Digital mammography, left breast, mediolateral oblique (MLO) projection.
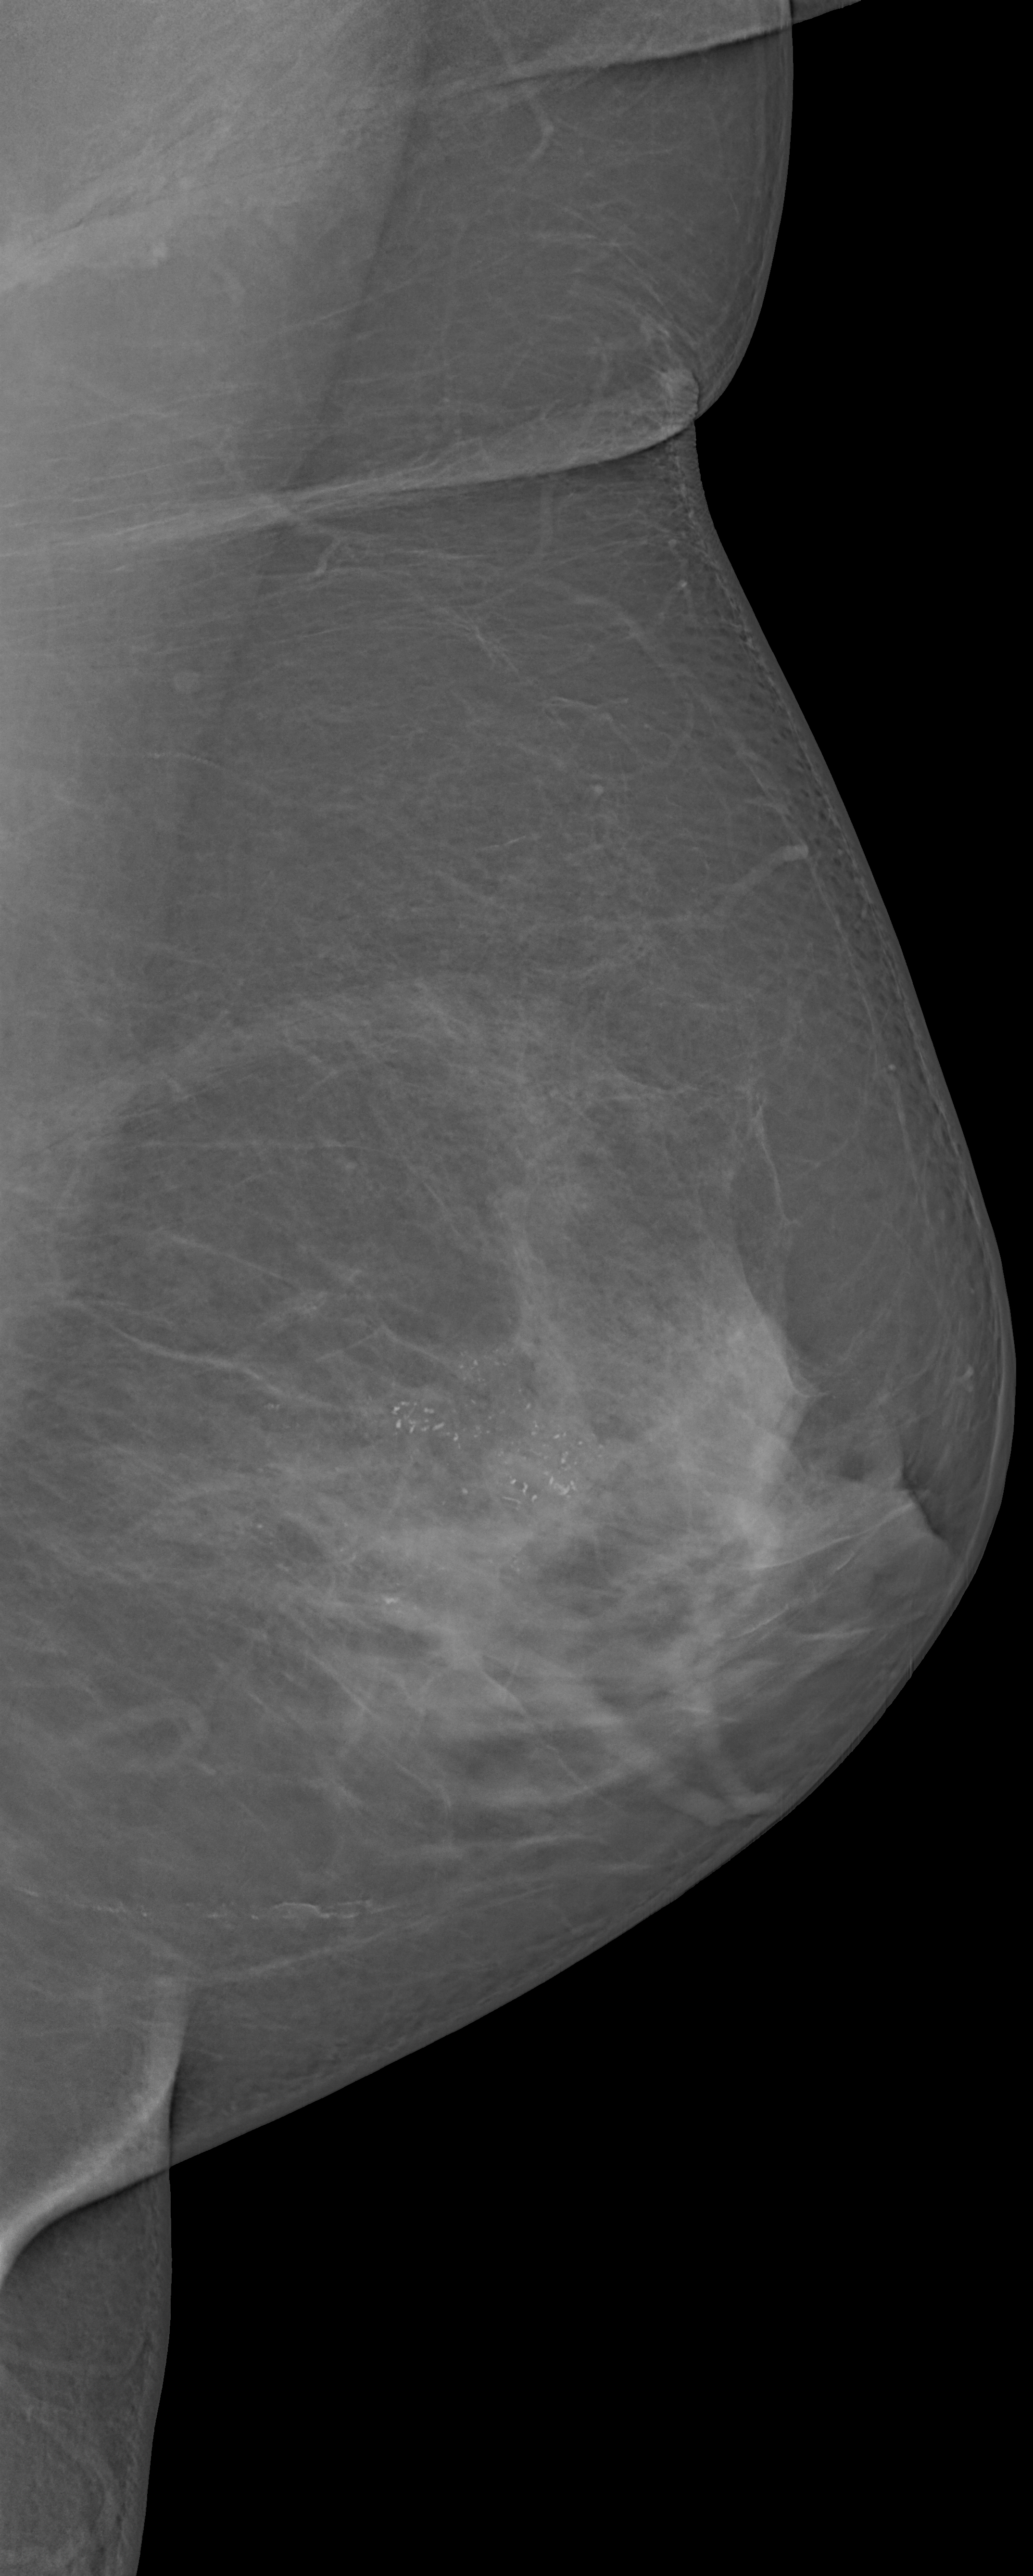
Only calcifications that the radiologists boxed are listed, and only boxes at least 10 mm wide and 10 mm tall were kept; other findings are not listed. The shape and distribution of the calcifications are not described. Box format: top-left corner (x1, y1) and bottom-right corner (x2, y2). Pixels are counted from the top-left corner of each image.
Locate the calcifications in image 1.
In image 1, one box marks calcifications, at {"x1": 225, "y1": 1286, "x2": 605, "y2": 1624}.
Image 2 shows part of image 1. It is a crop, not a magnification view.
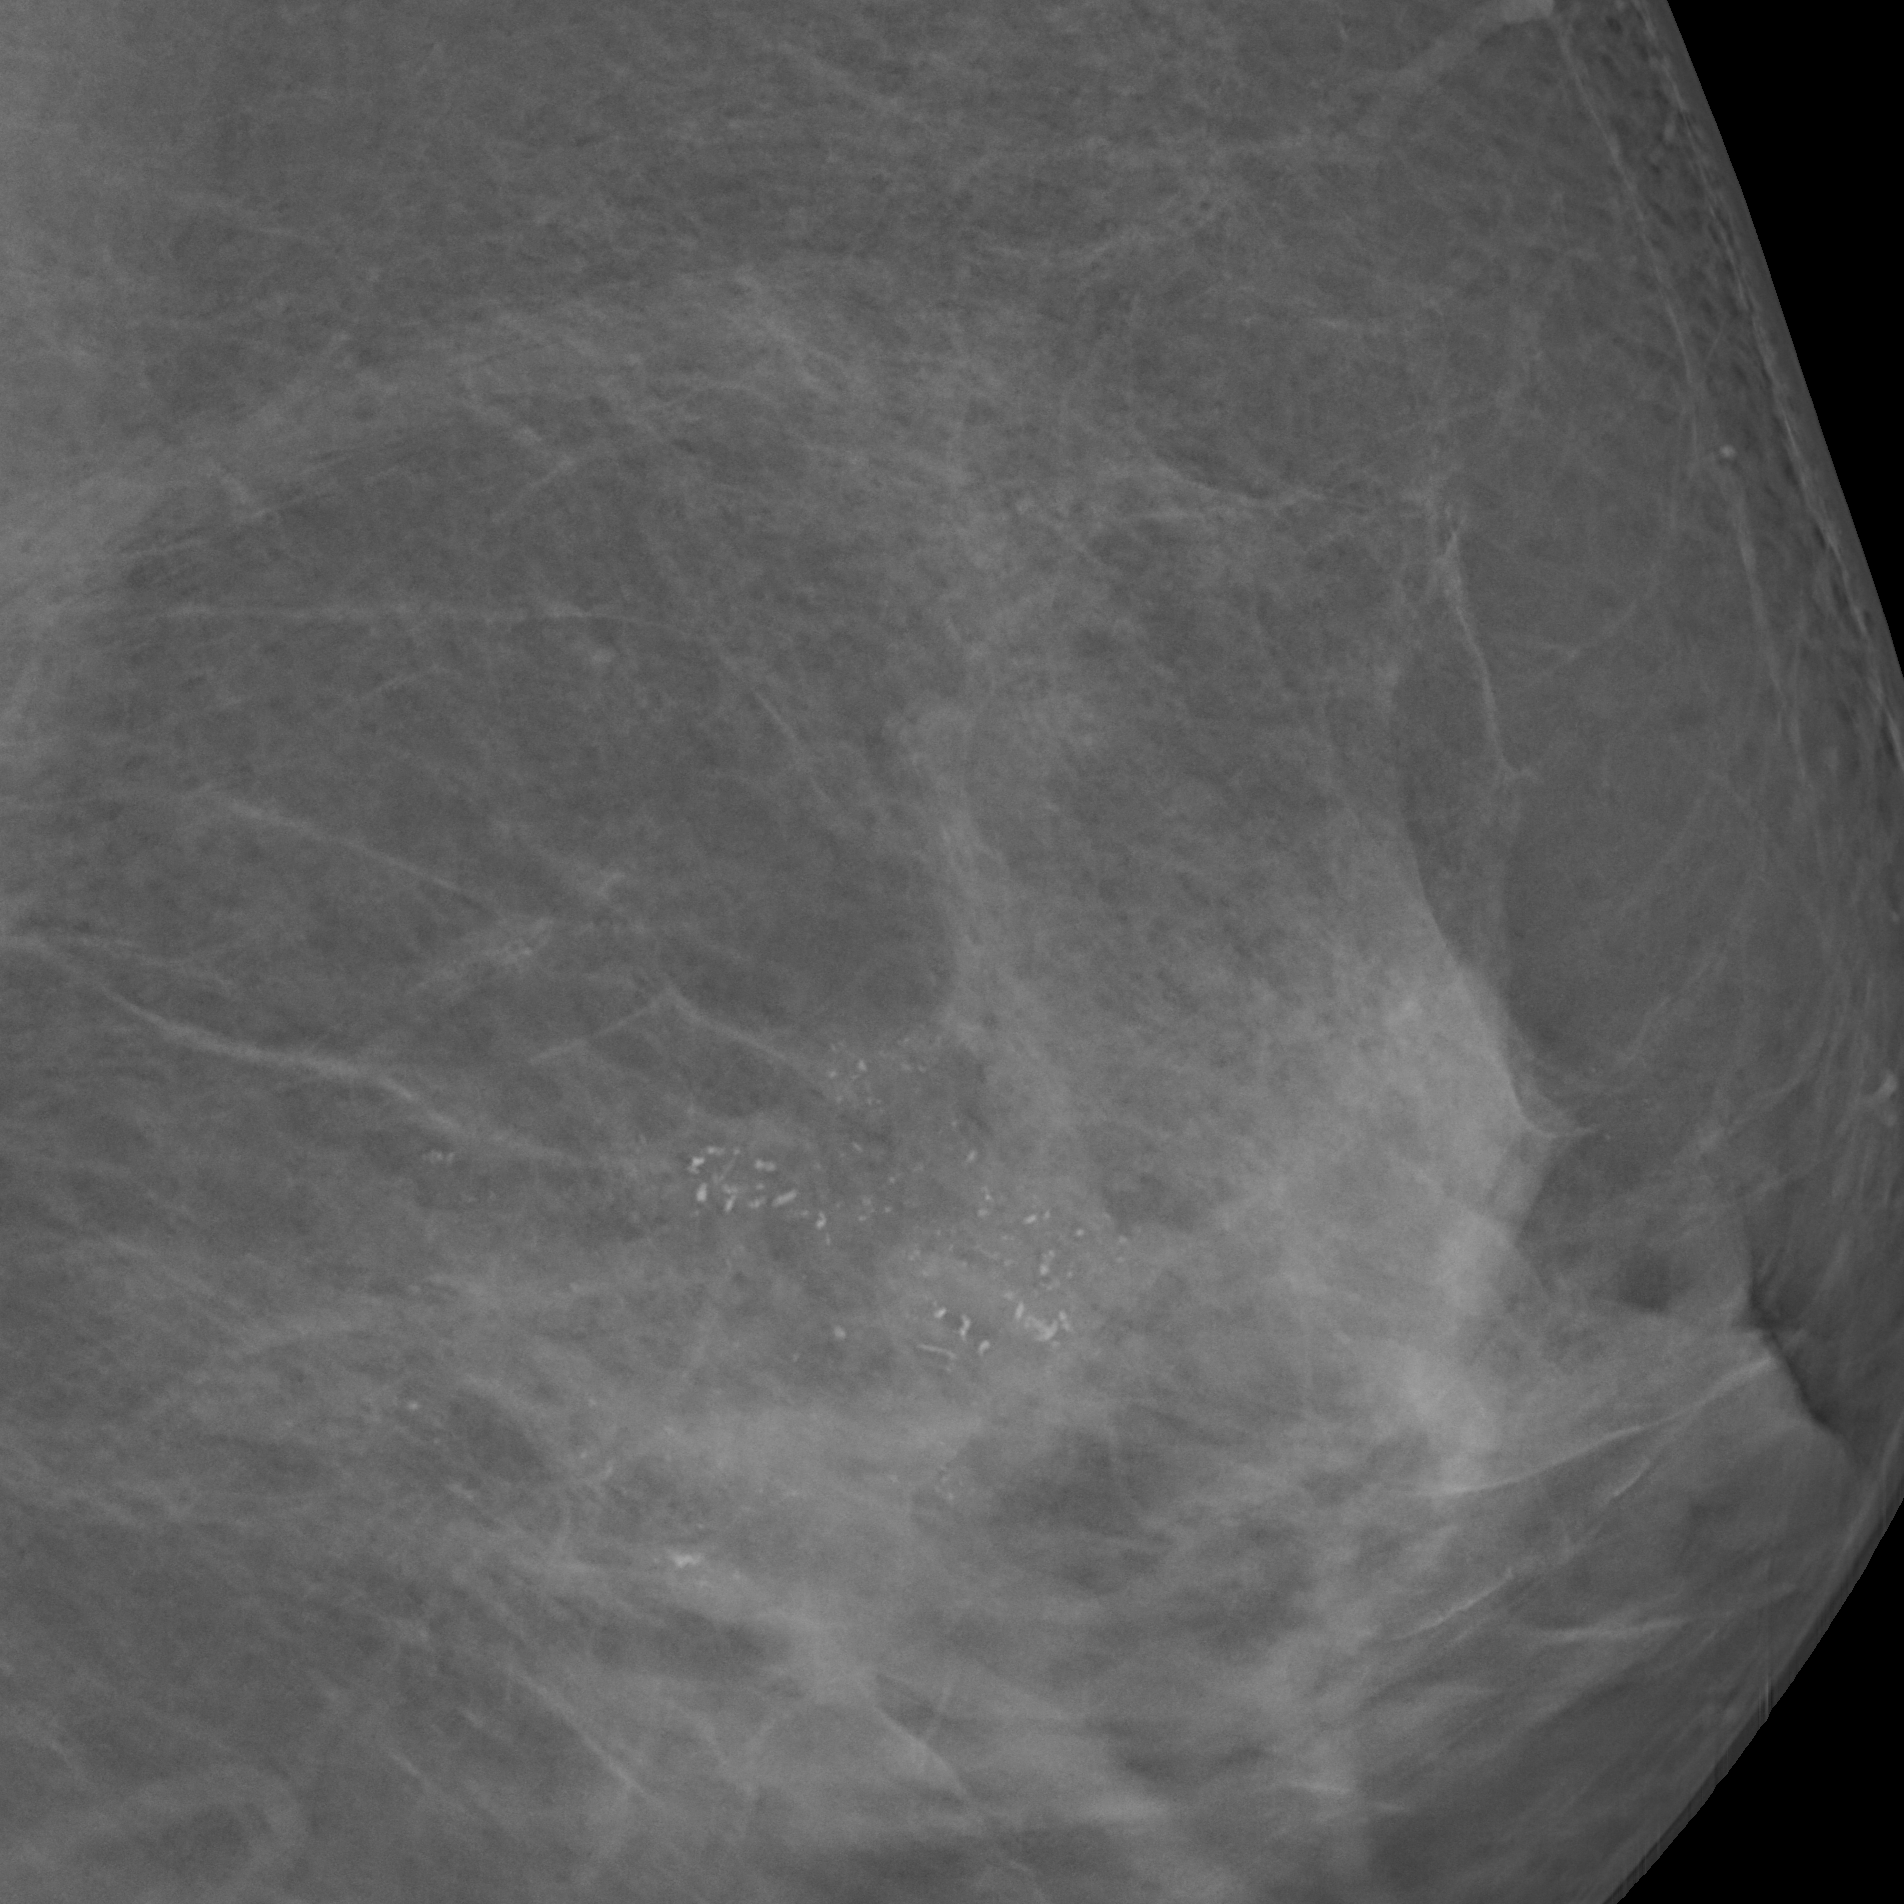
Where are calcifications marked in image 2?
Marked in image 2: calcifications, at {"x1": 341, "y1": 907, "x2": 1131, "y2": 1610}.